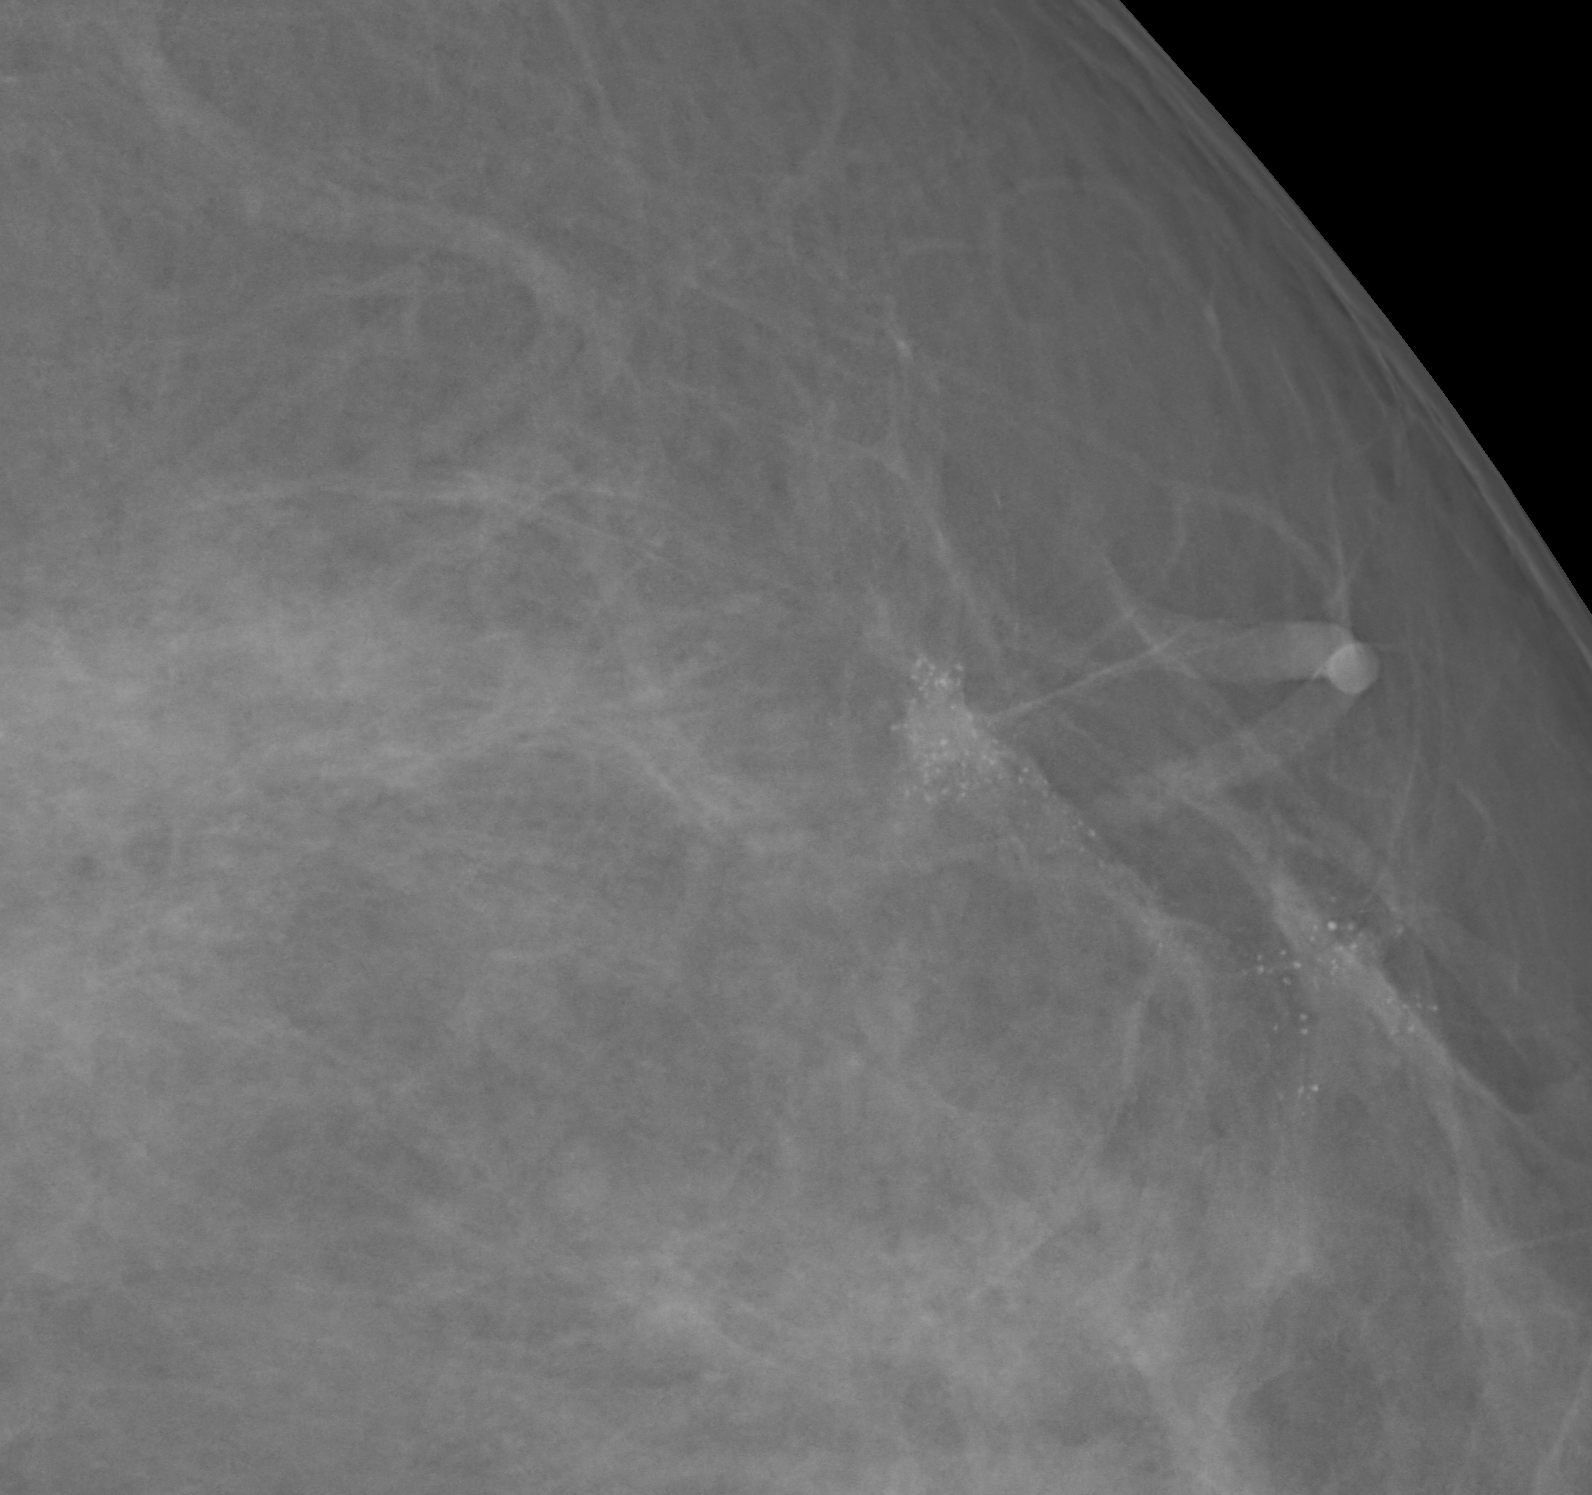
This image is cropped from a mammogram.
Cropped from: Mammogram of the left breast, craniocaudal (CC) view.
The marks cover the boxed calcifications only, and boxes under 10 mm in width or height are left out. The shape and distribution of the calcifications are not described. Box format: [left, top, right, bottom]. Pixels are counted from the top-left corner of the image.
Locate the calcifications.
In the image, one box marks microcalcifications, at [859, 638, 1454, 1133].